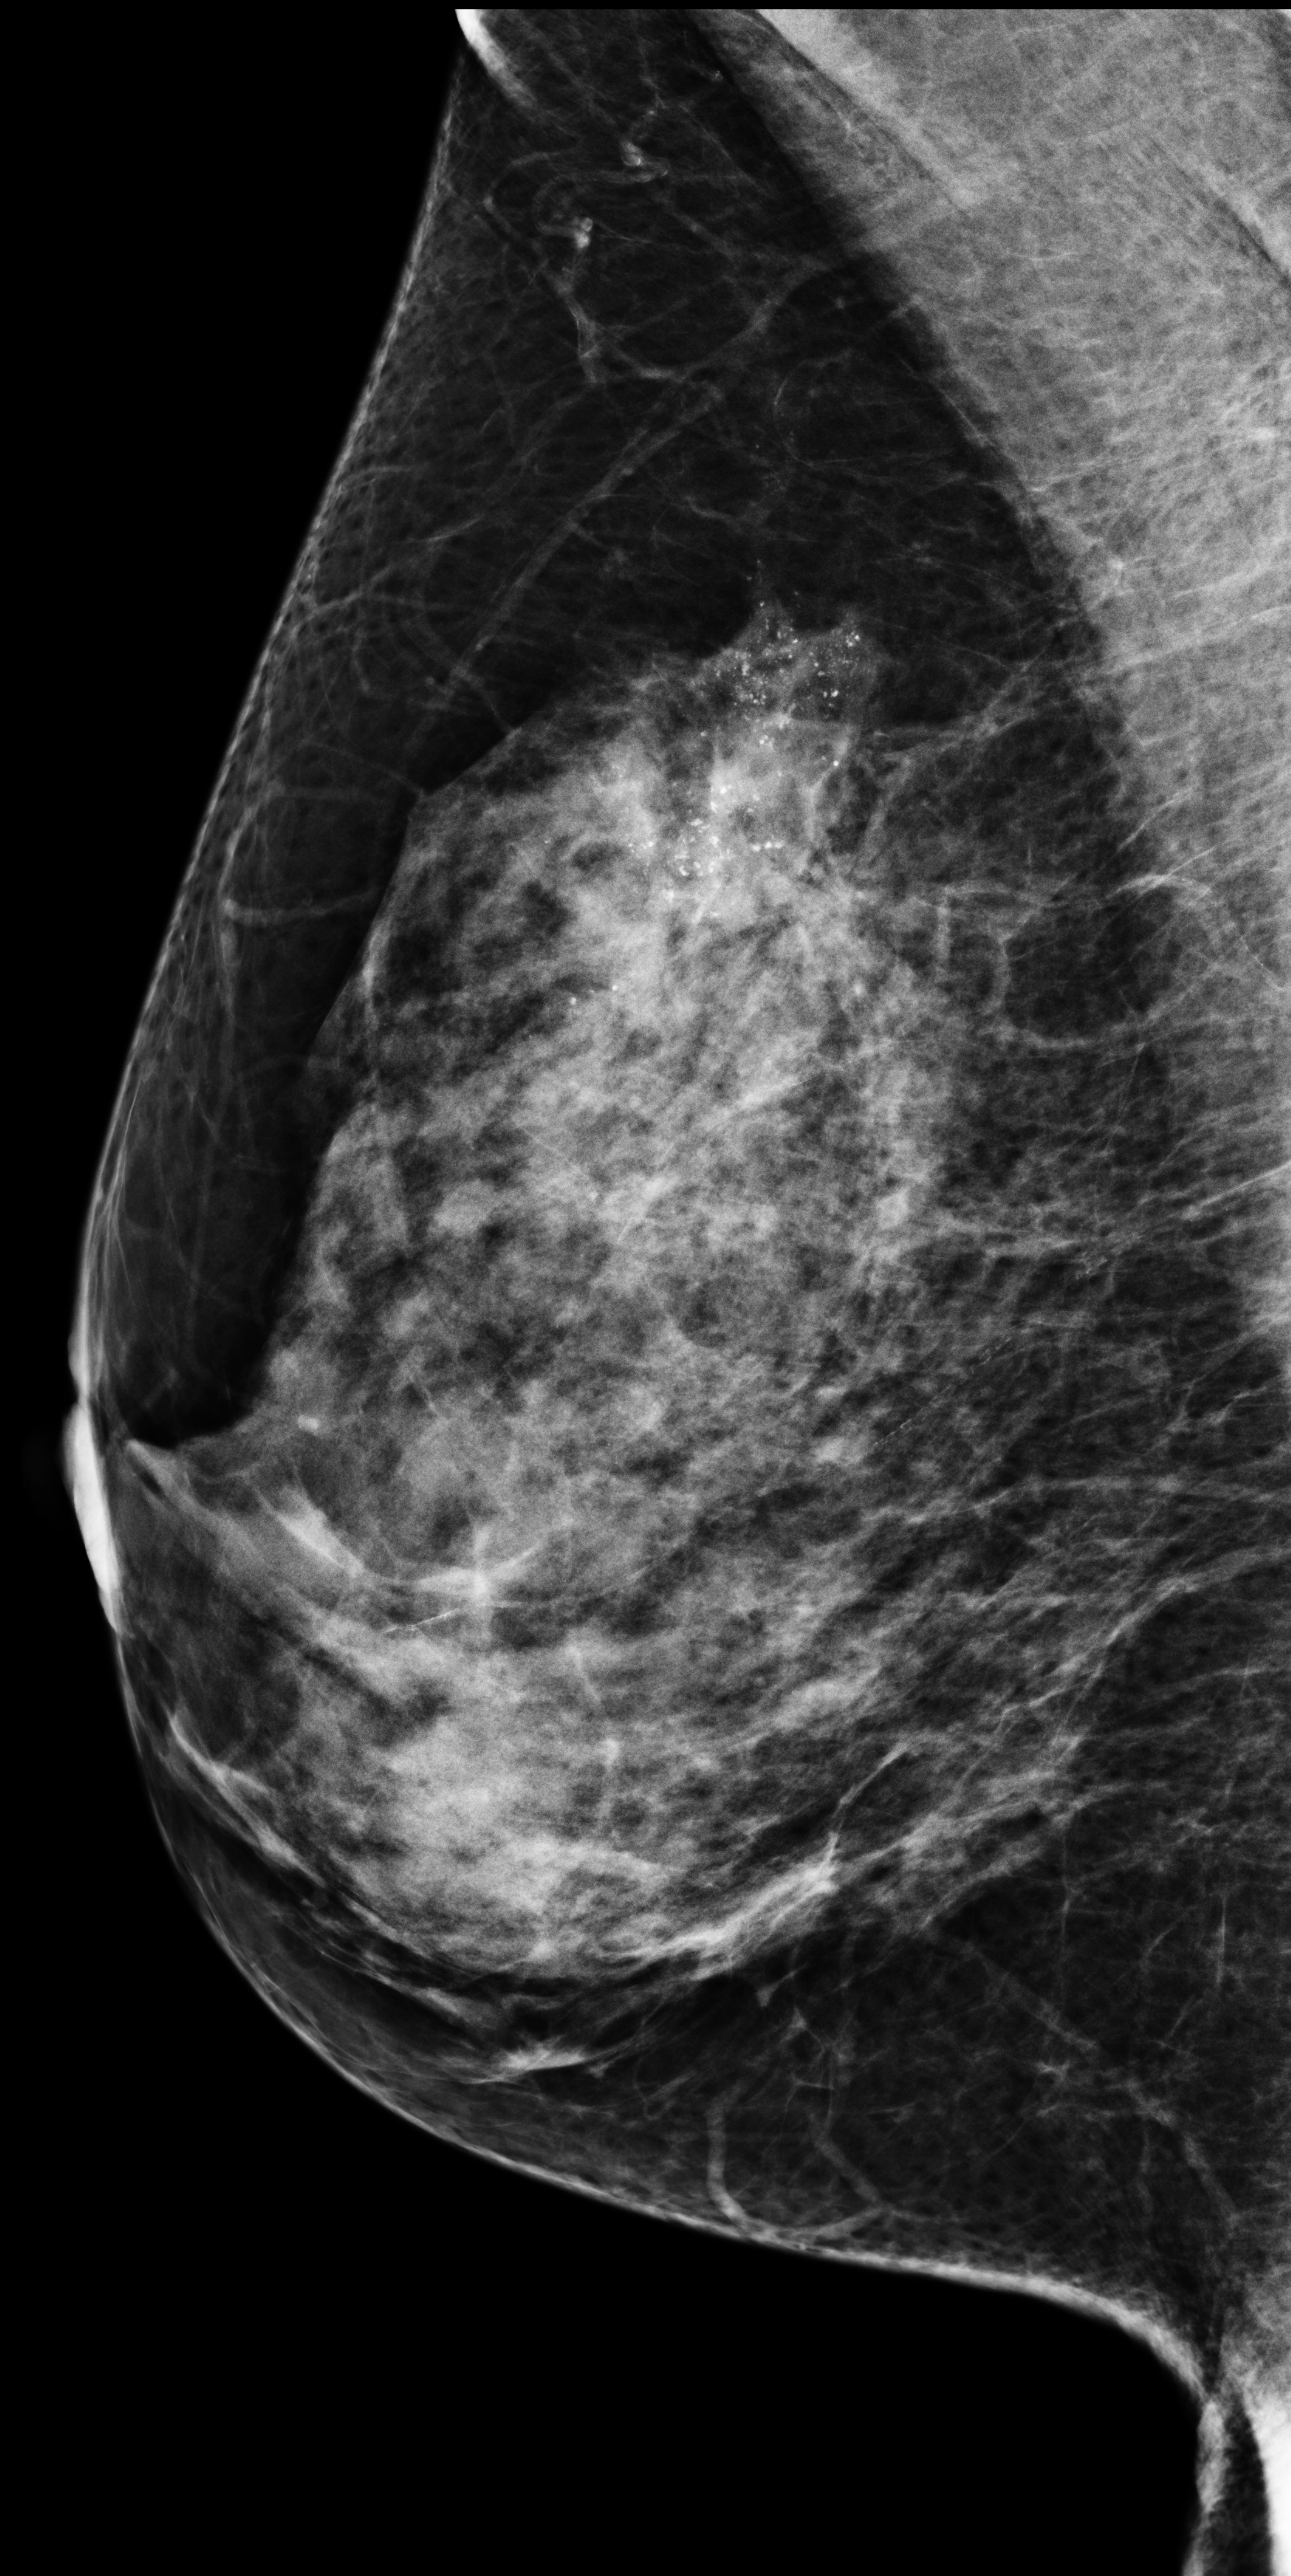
Examination: mammography. Right breast, mediolateral oblique view.
The image comes from a Hologic system.
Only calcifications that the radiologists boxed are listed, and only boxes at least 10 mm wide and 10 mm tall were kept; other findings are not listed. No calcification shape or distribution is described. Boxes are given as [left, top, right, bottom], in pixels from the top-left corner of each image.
Marked calcifications in image 1: [599, 611, 904, 928]
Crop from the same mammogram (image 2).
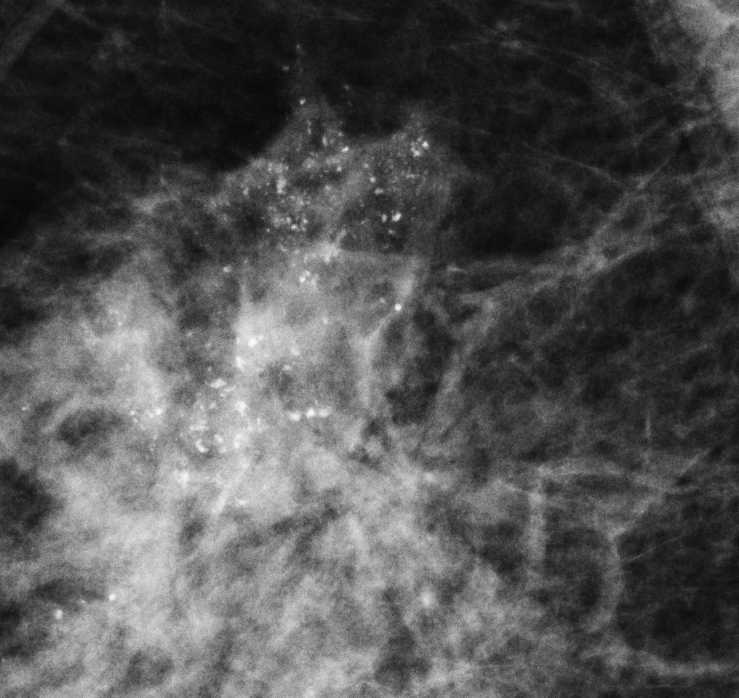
Marked calcifications in image 2: [92, 111, 486, 520]